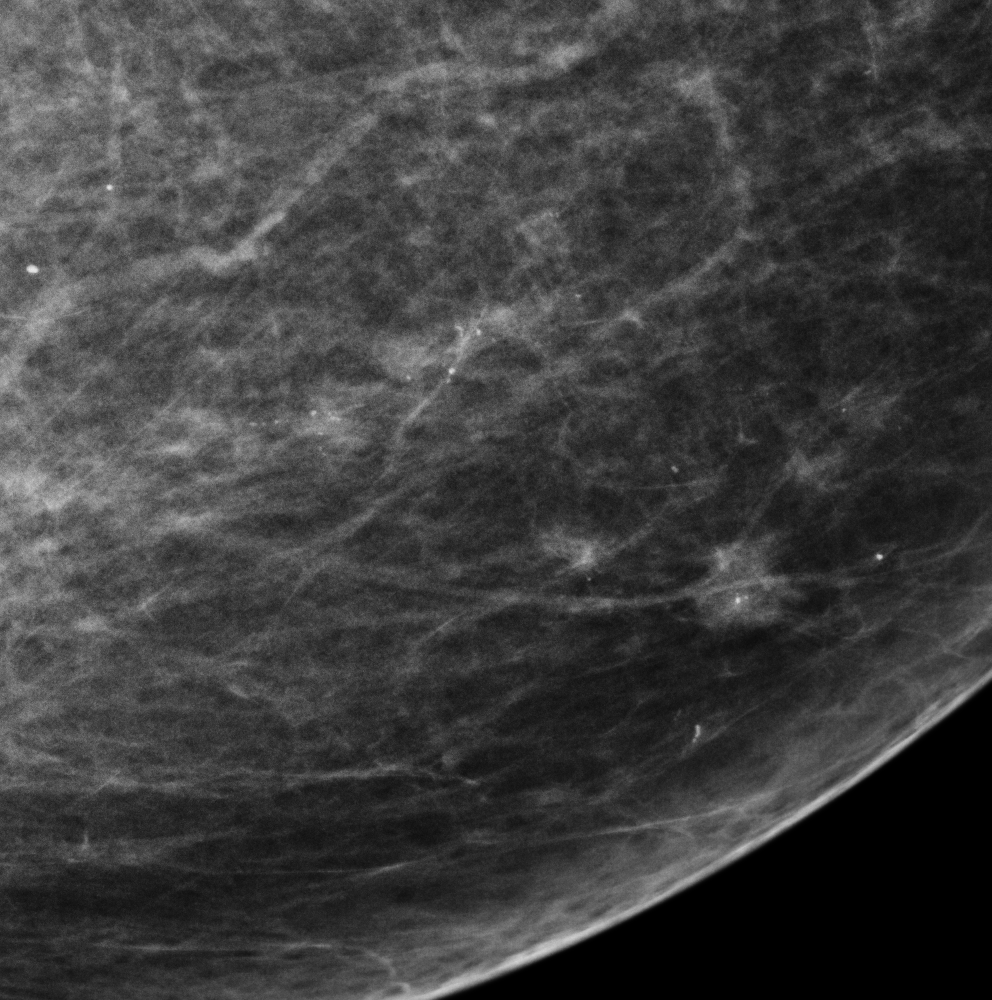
Cropped detail of a digital mammogram.
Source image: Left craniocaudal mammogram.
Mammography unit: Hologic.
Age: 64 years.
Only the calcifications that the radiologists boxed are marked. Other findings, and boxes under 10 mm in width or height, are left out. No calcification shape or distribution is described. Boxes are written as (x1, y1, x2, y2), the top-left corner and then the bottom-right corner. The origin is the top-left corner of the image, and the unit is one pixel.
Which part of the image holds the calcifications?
In the image, one box marks calcifications, at (205, 296, 580, 447).